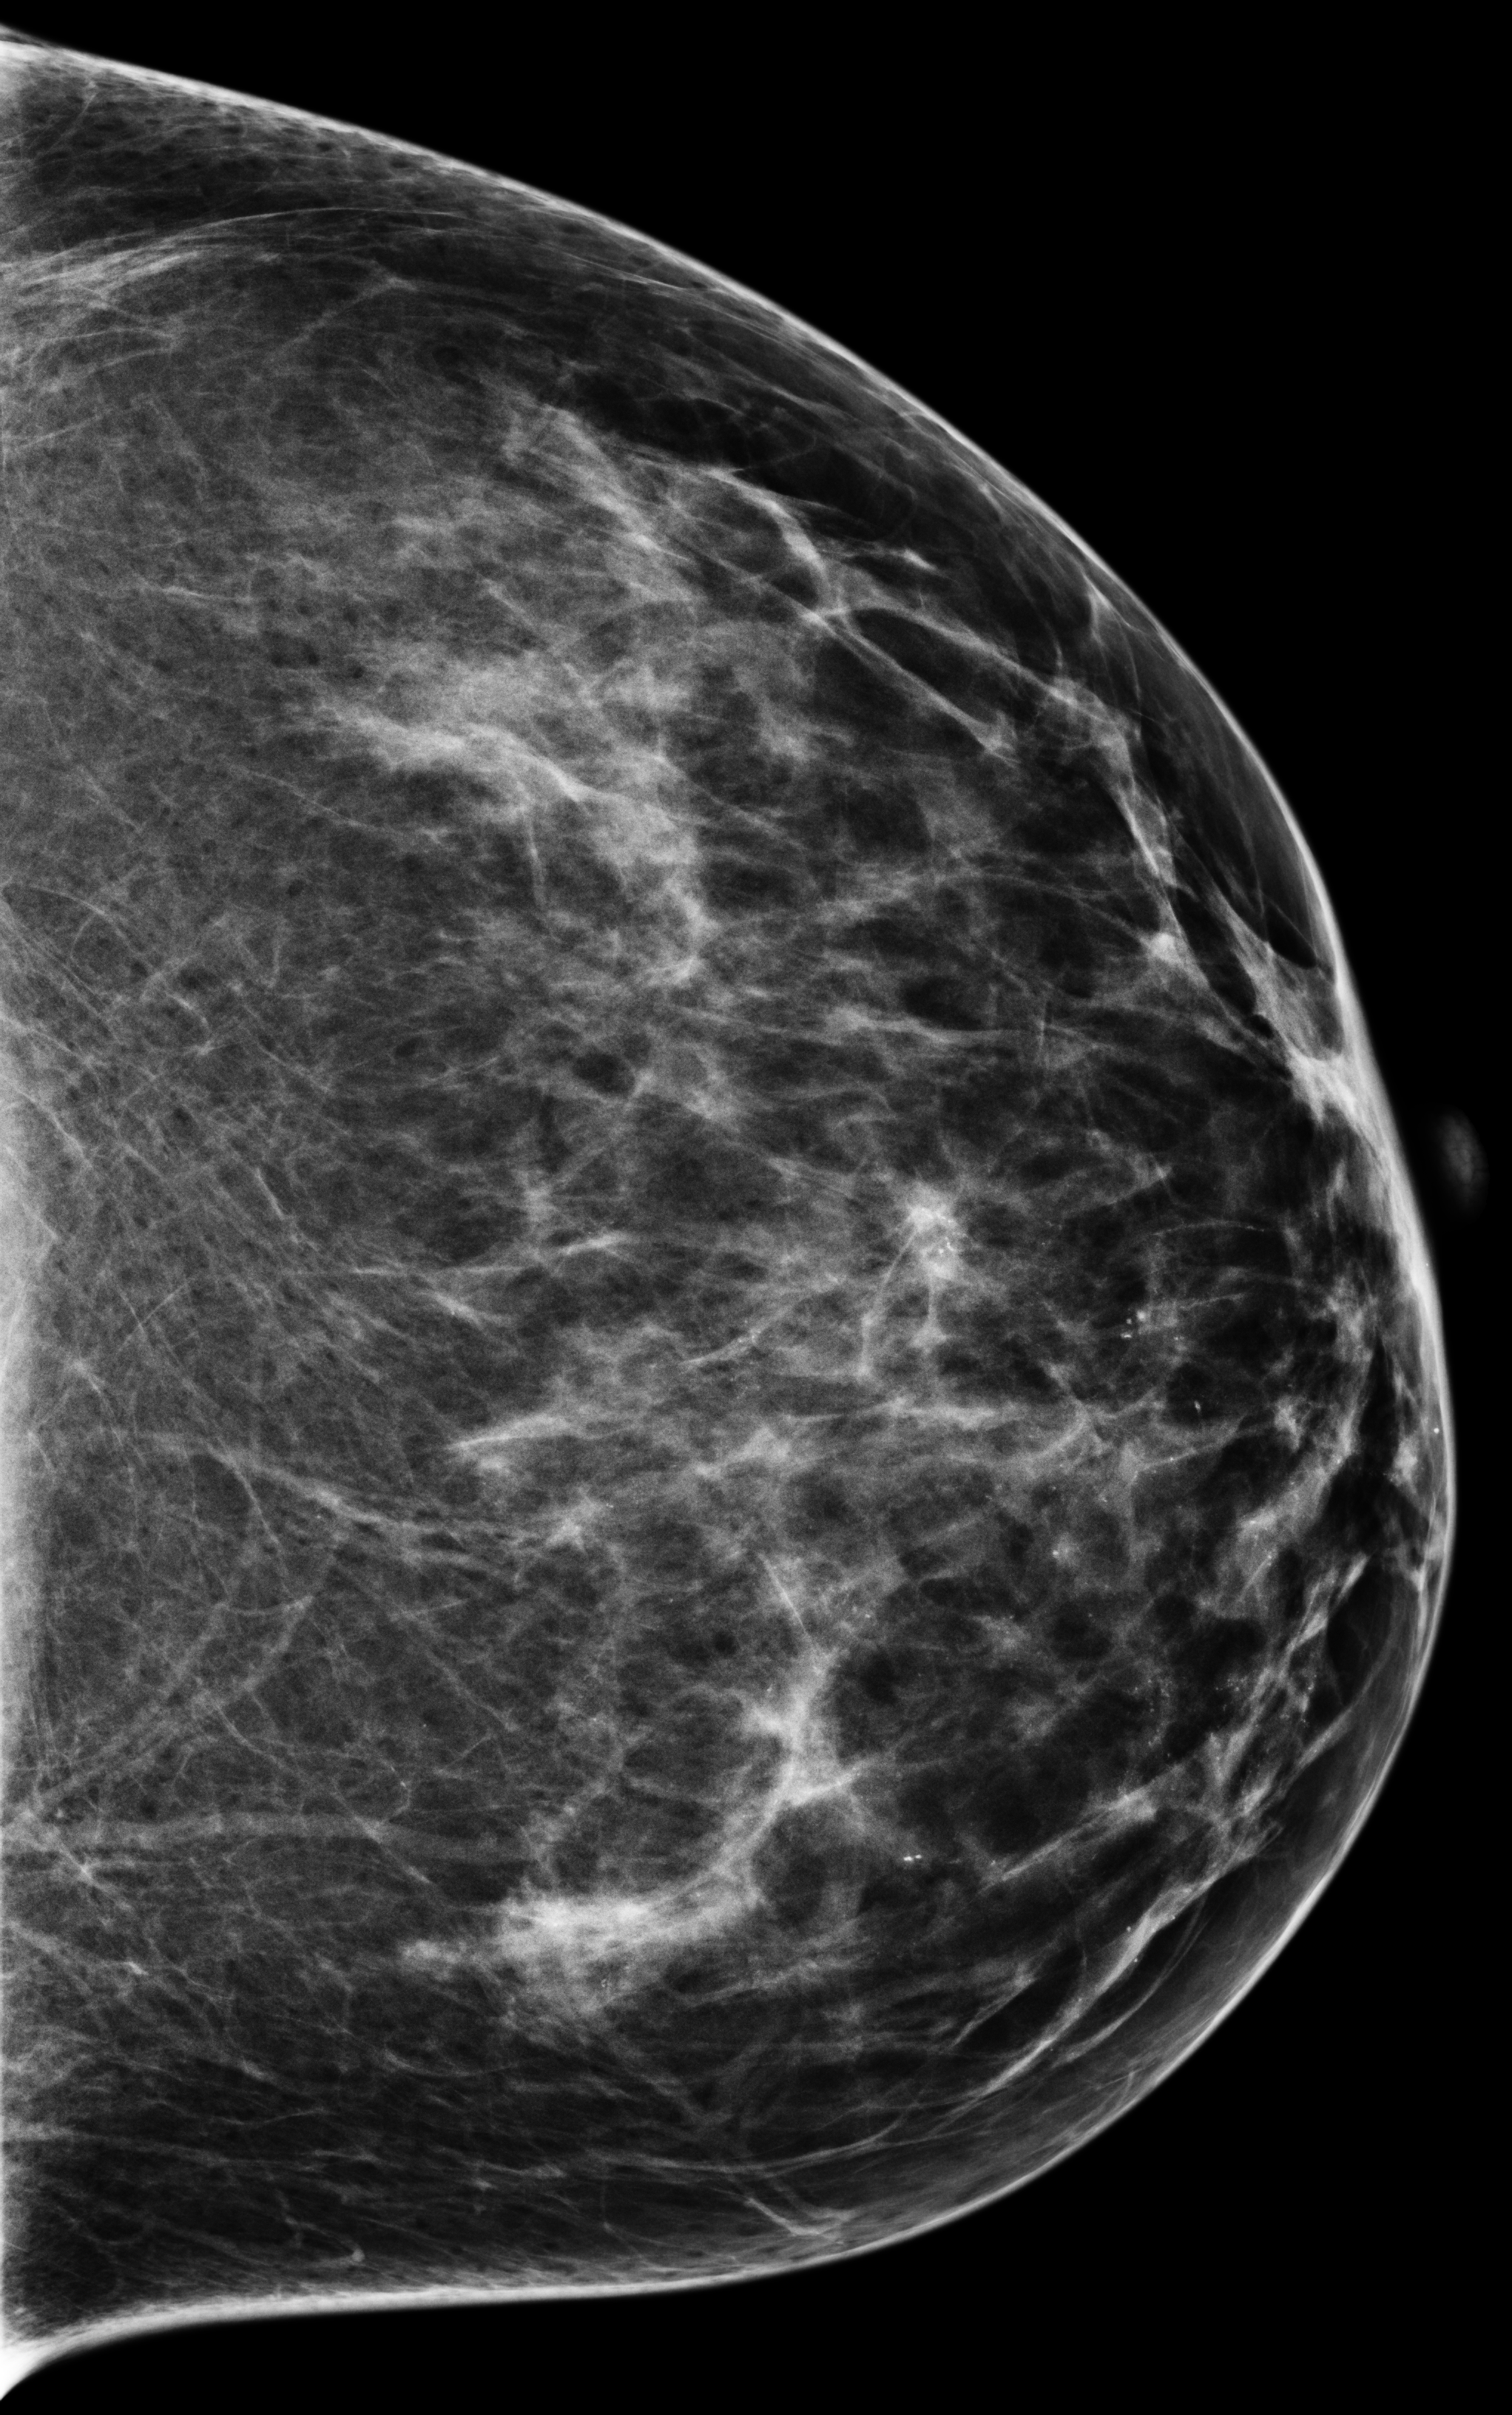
Mammogram of the left breast, craniocaudal (CC) view.
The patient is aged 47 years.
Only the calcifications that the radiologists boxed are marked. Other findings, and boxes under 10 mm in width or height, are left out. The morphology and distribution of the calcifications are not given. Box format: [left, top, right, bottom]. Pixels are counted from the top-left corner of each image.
{"image": 1, "finding": "calcifications", "boxes": [[760, 1548, 1053, 1711], [1010, 1252, 1247, 1489]]}
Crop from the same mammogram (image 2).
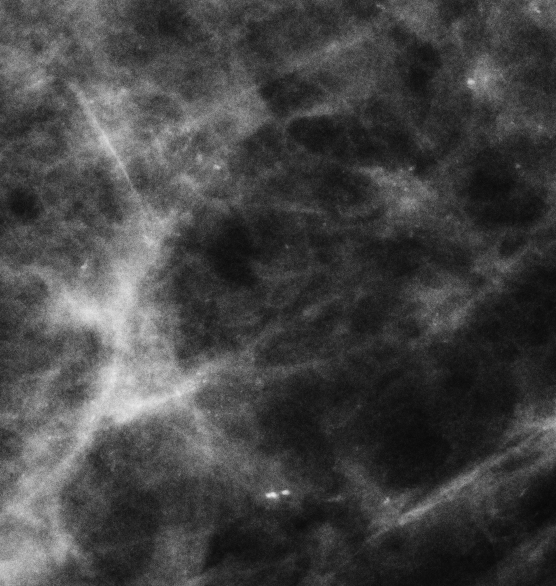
{"image": 2, "finding": "calcifications", "boxes": [[71, 75, 467, 296]]}
{"image": 2, "shows_boxes_of_image_1": "first"}
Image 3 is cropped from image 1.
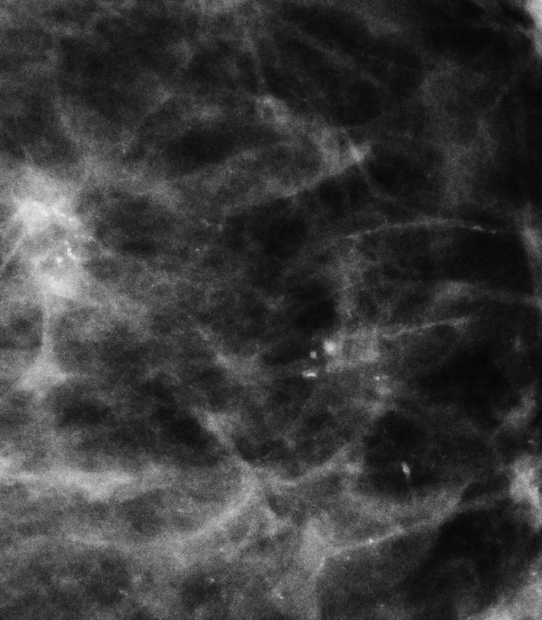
{"image": 3, "finding": "calcifications", "boxes": [[153, 261, 473, 581]]}
{"image": 3, "shows_boxes_of_image_1": "second"}